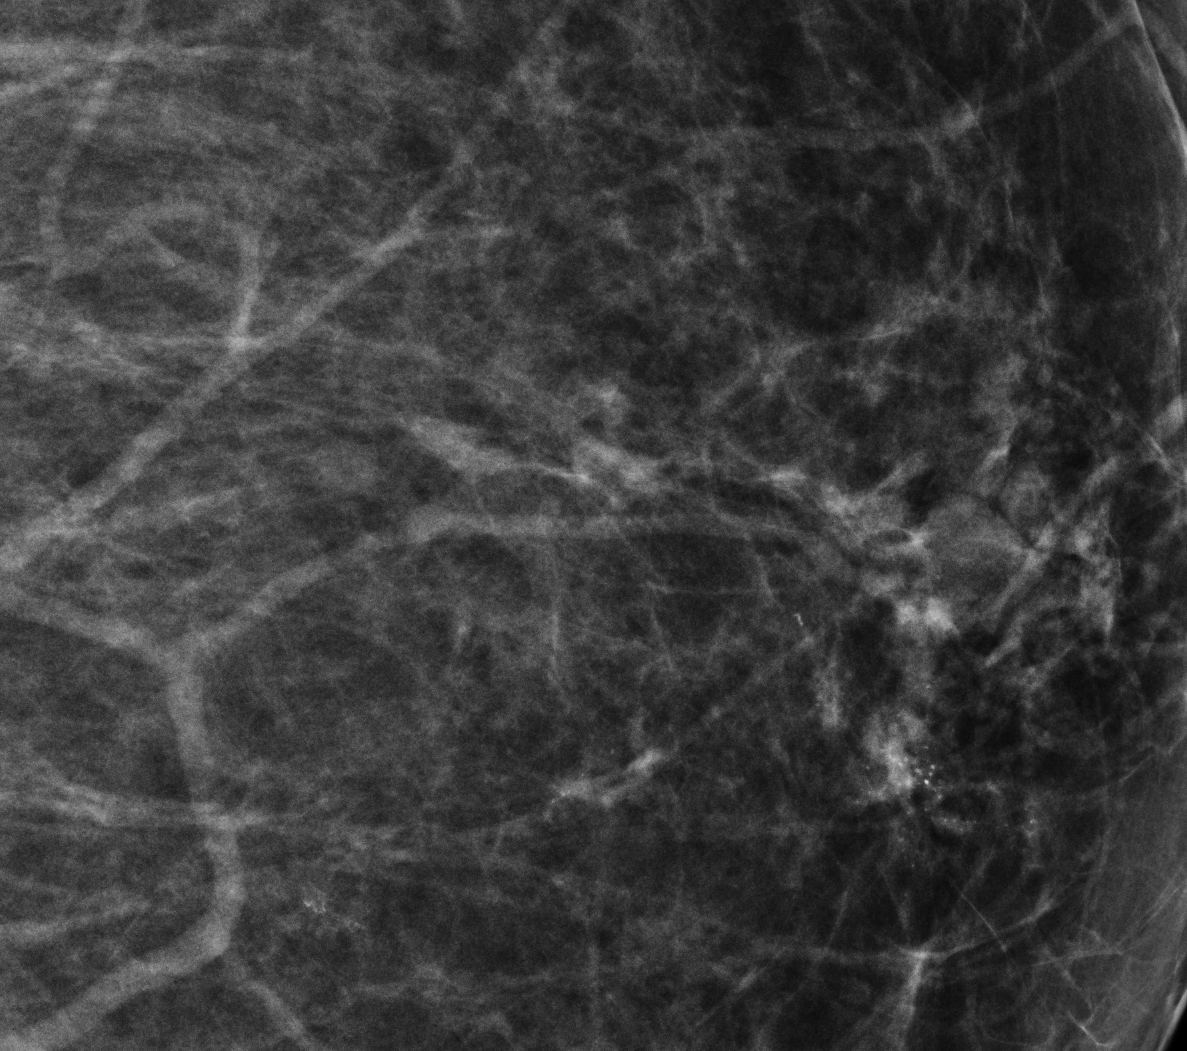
Cropped detail of a digital mammogram.
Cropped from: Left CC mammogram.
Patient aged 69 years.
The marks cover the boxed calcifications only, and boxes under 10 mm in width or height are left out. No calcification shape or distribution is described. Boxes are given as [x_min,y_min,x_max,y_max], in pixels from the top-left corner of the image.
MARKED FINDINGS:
Marked: microcalcifications, at [248,829,408,1004] and [813,574,1066,924].